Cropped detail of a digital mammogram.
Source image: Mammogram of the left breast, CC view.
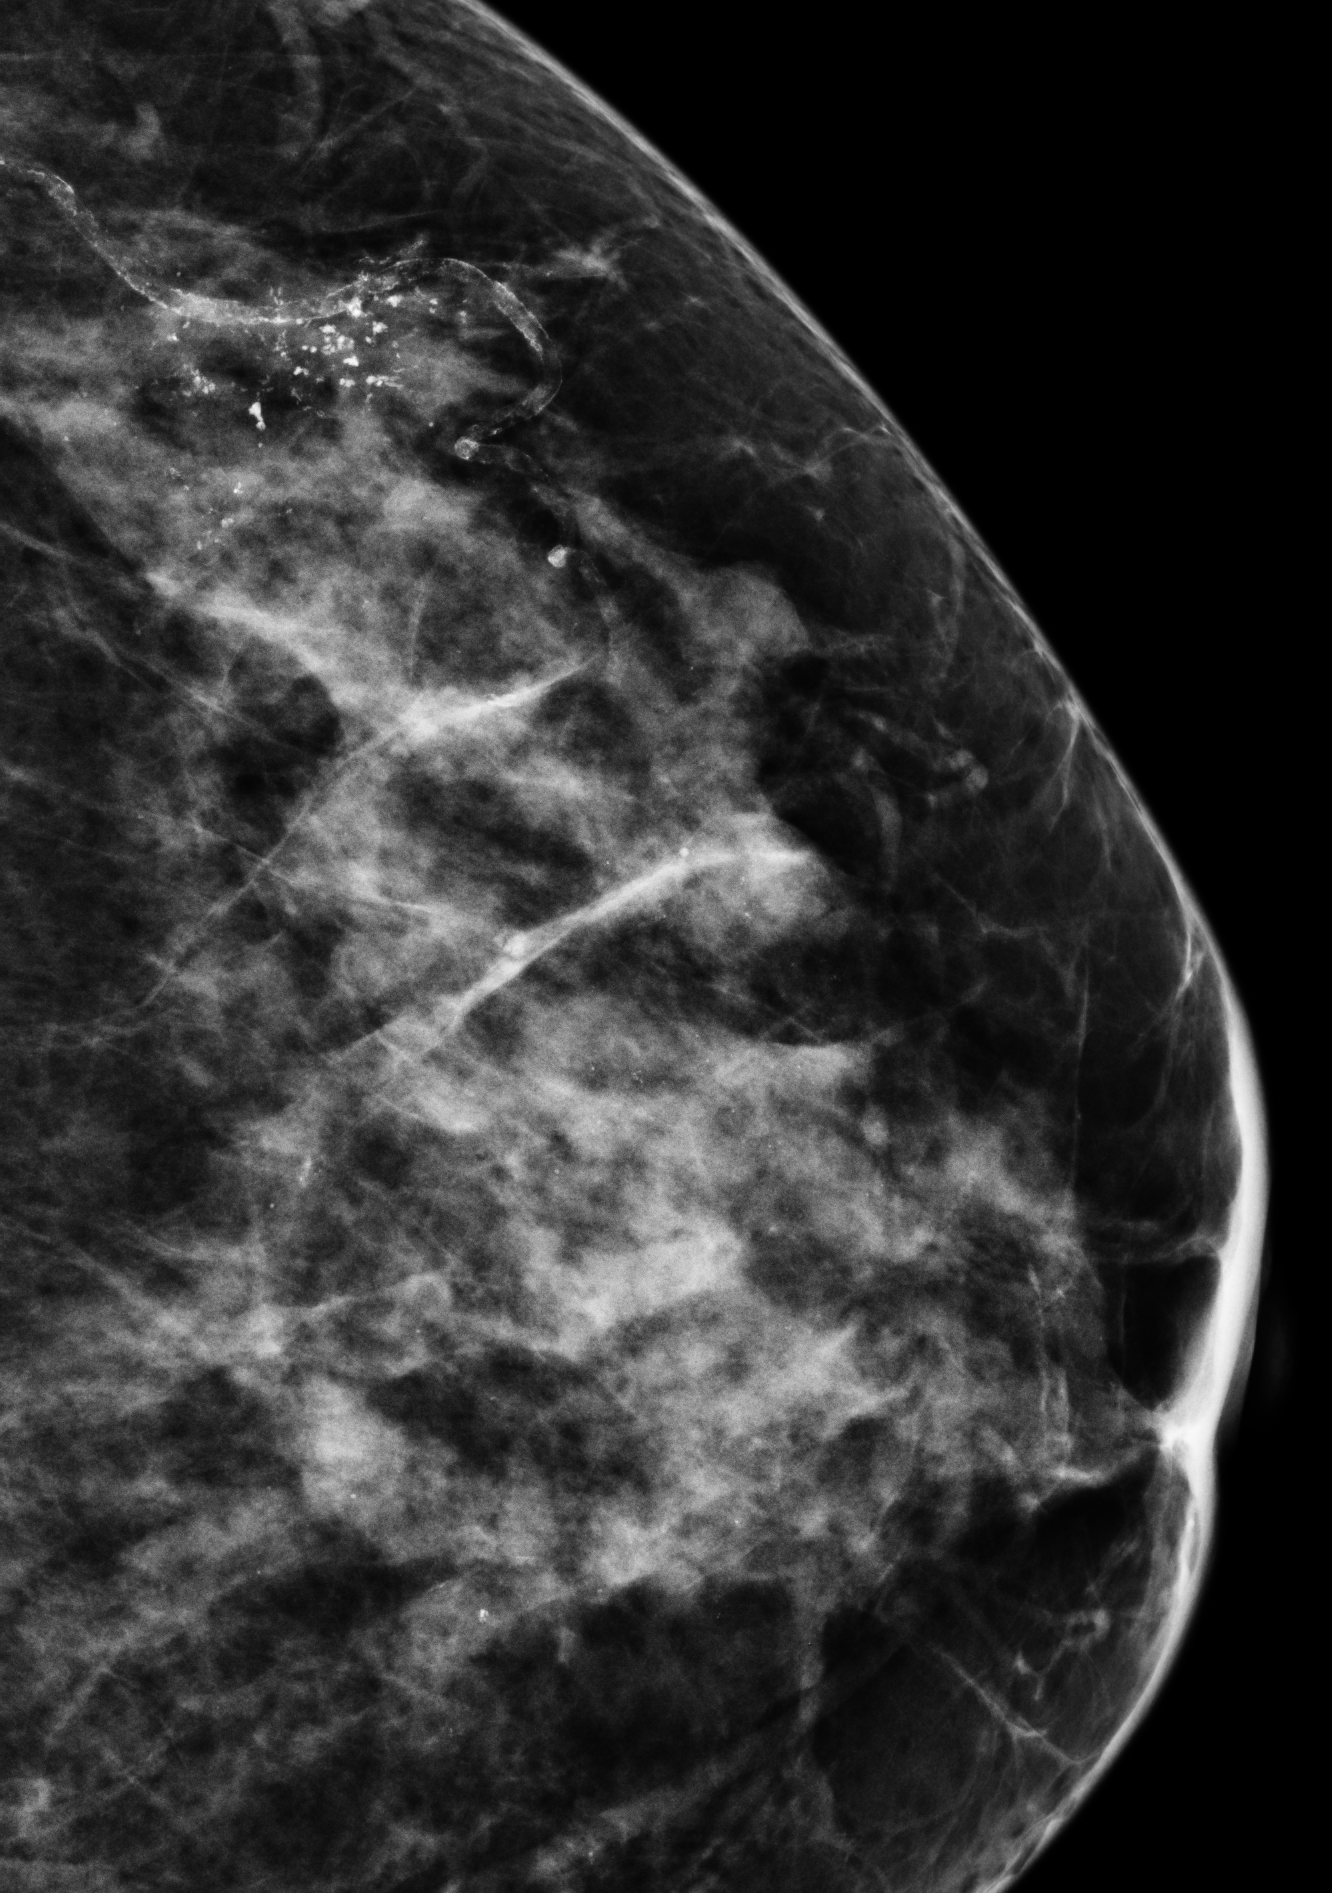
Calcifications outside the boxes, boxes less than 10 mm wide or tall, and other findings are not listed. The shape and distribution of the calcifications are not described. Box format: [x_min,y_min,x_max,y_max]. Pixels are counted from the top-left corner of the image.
{"finding": "calcifications", "boxes": [[129,251,557,545]]}